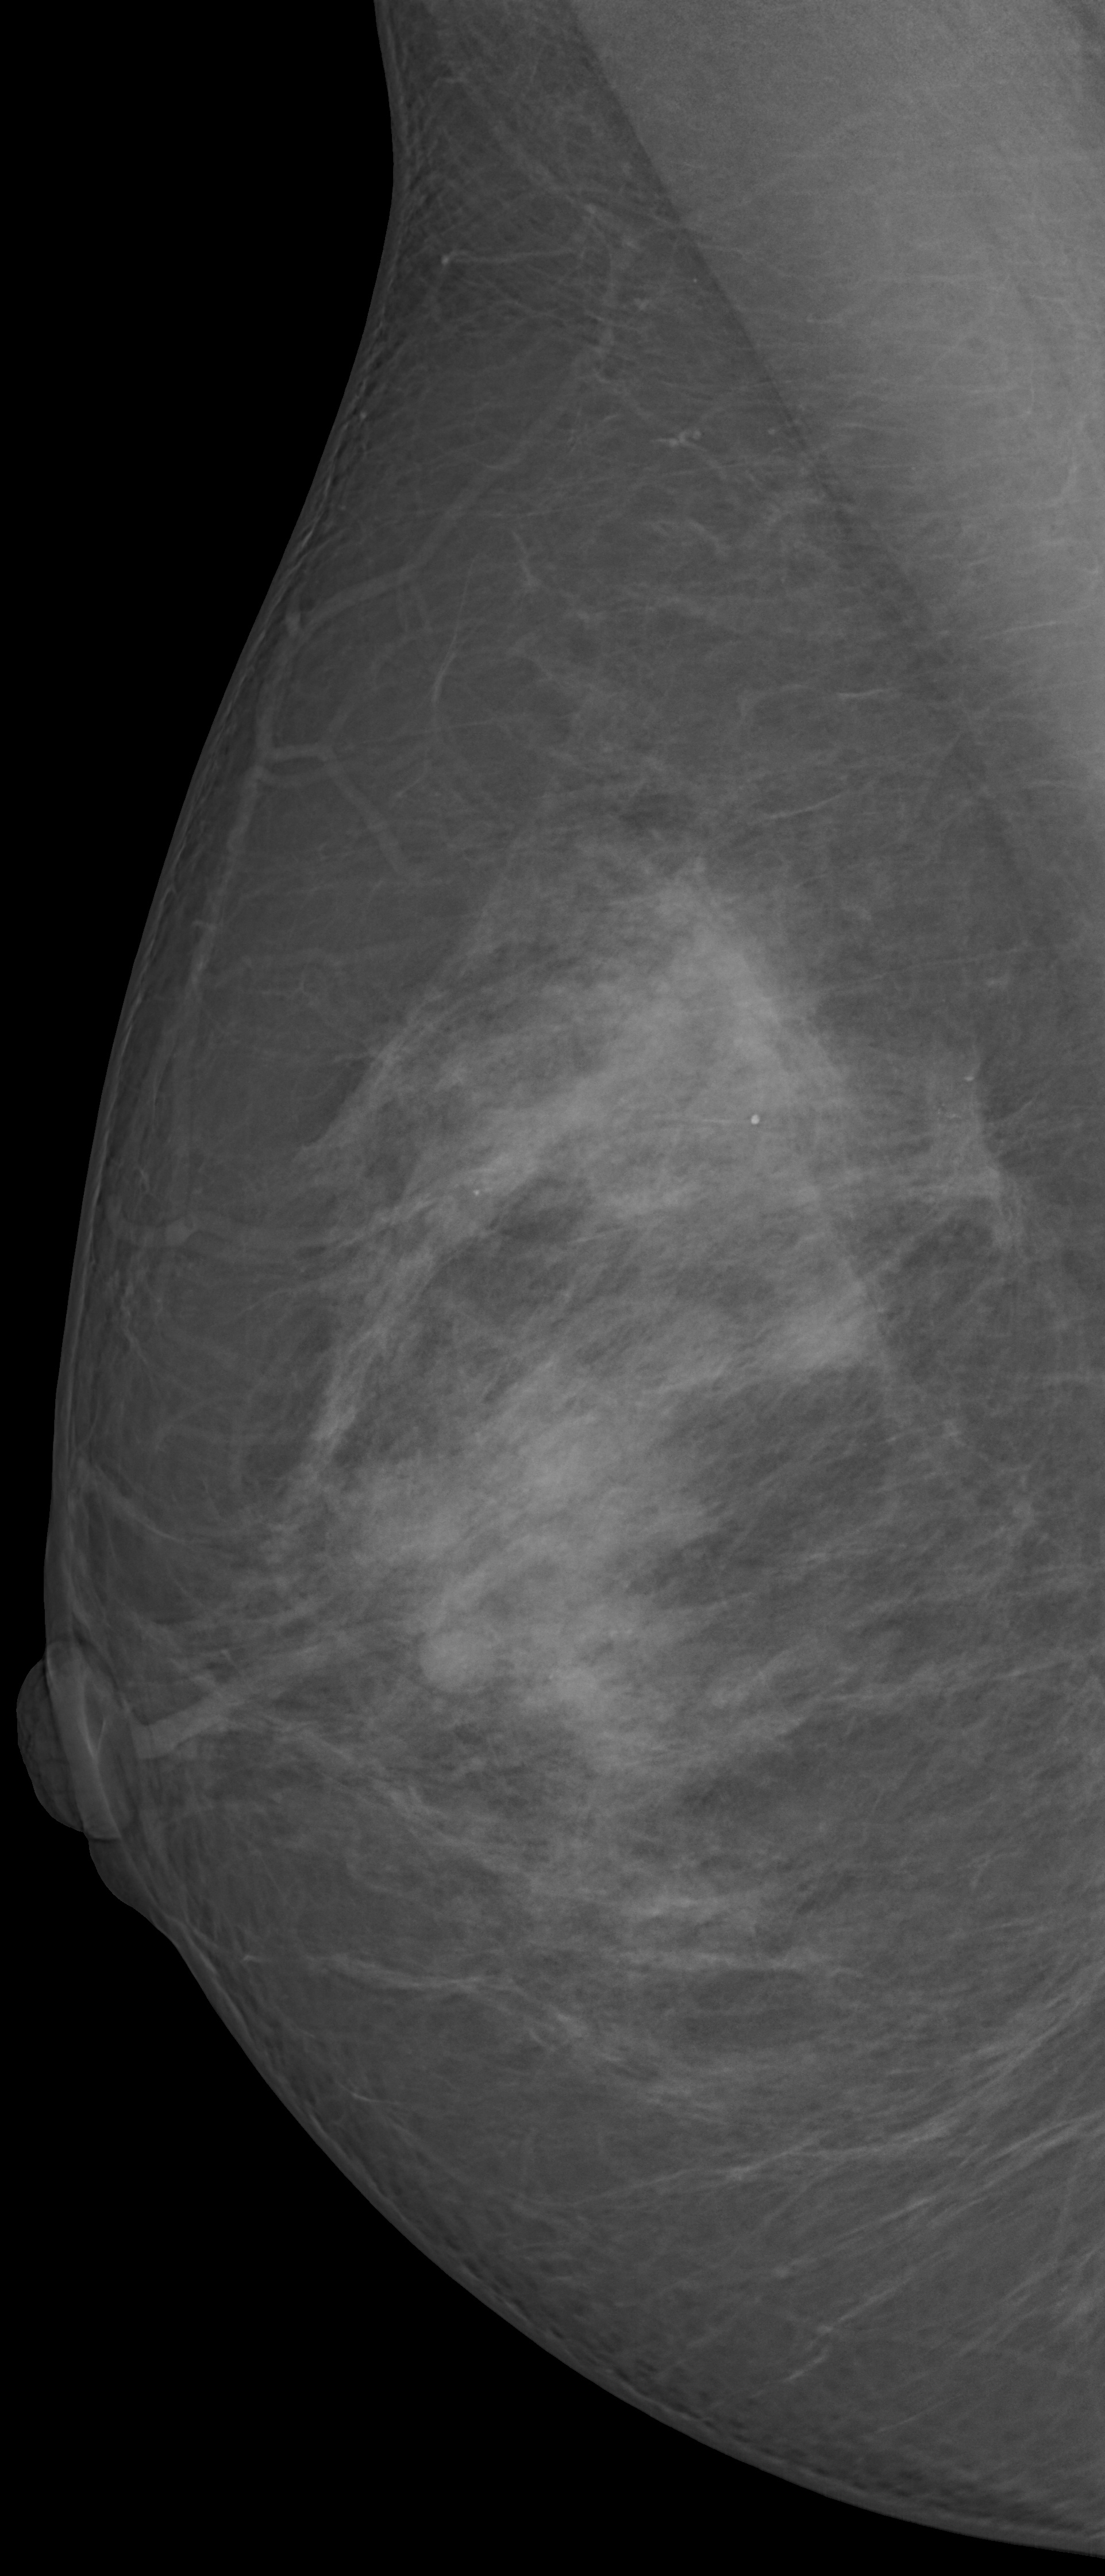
Mammogram of the right breast, MLO view.
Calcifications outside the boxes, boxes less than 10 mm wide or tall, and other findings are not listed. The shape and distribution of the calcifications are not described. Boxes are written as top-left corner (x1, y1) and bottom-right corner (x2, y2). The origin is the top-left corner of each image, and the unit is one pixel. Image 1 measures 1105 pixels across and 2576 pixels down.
Microcalcifications are marked in image 1 (one box): {"x1": 880, "y1": 1026, "x2": 1010, "y2": 1212}.
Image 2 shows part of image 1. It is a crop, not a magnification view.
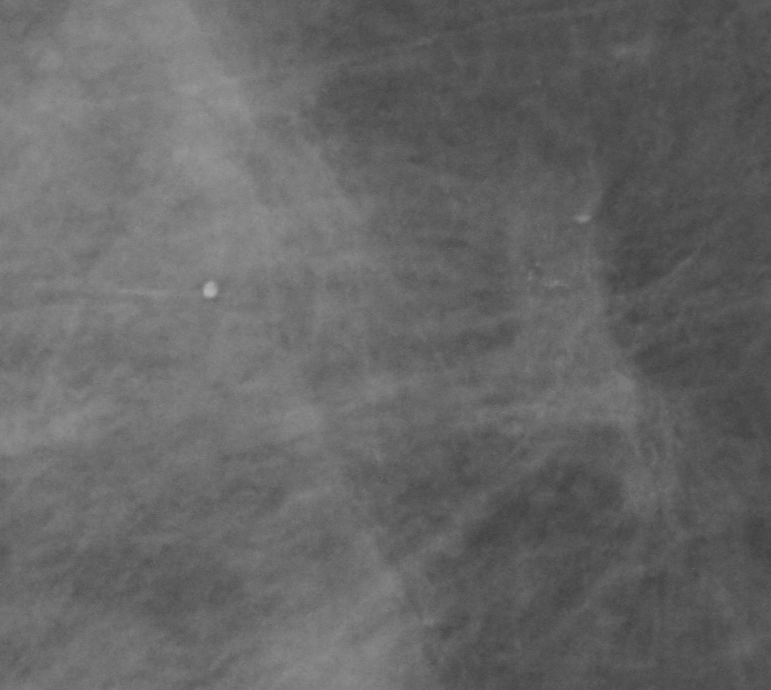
The marked calcifications lie within {"x1": 428, "y1": 127, "x2": 653, "y2": 451} in image 2.